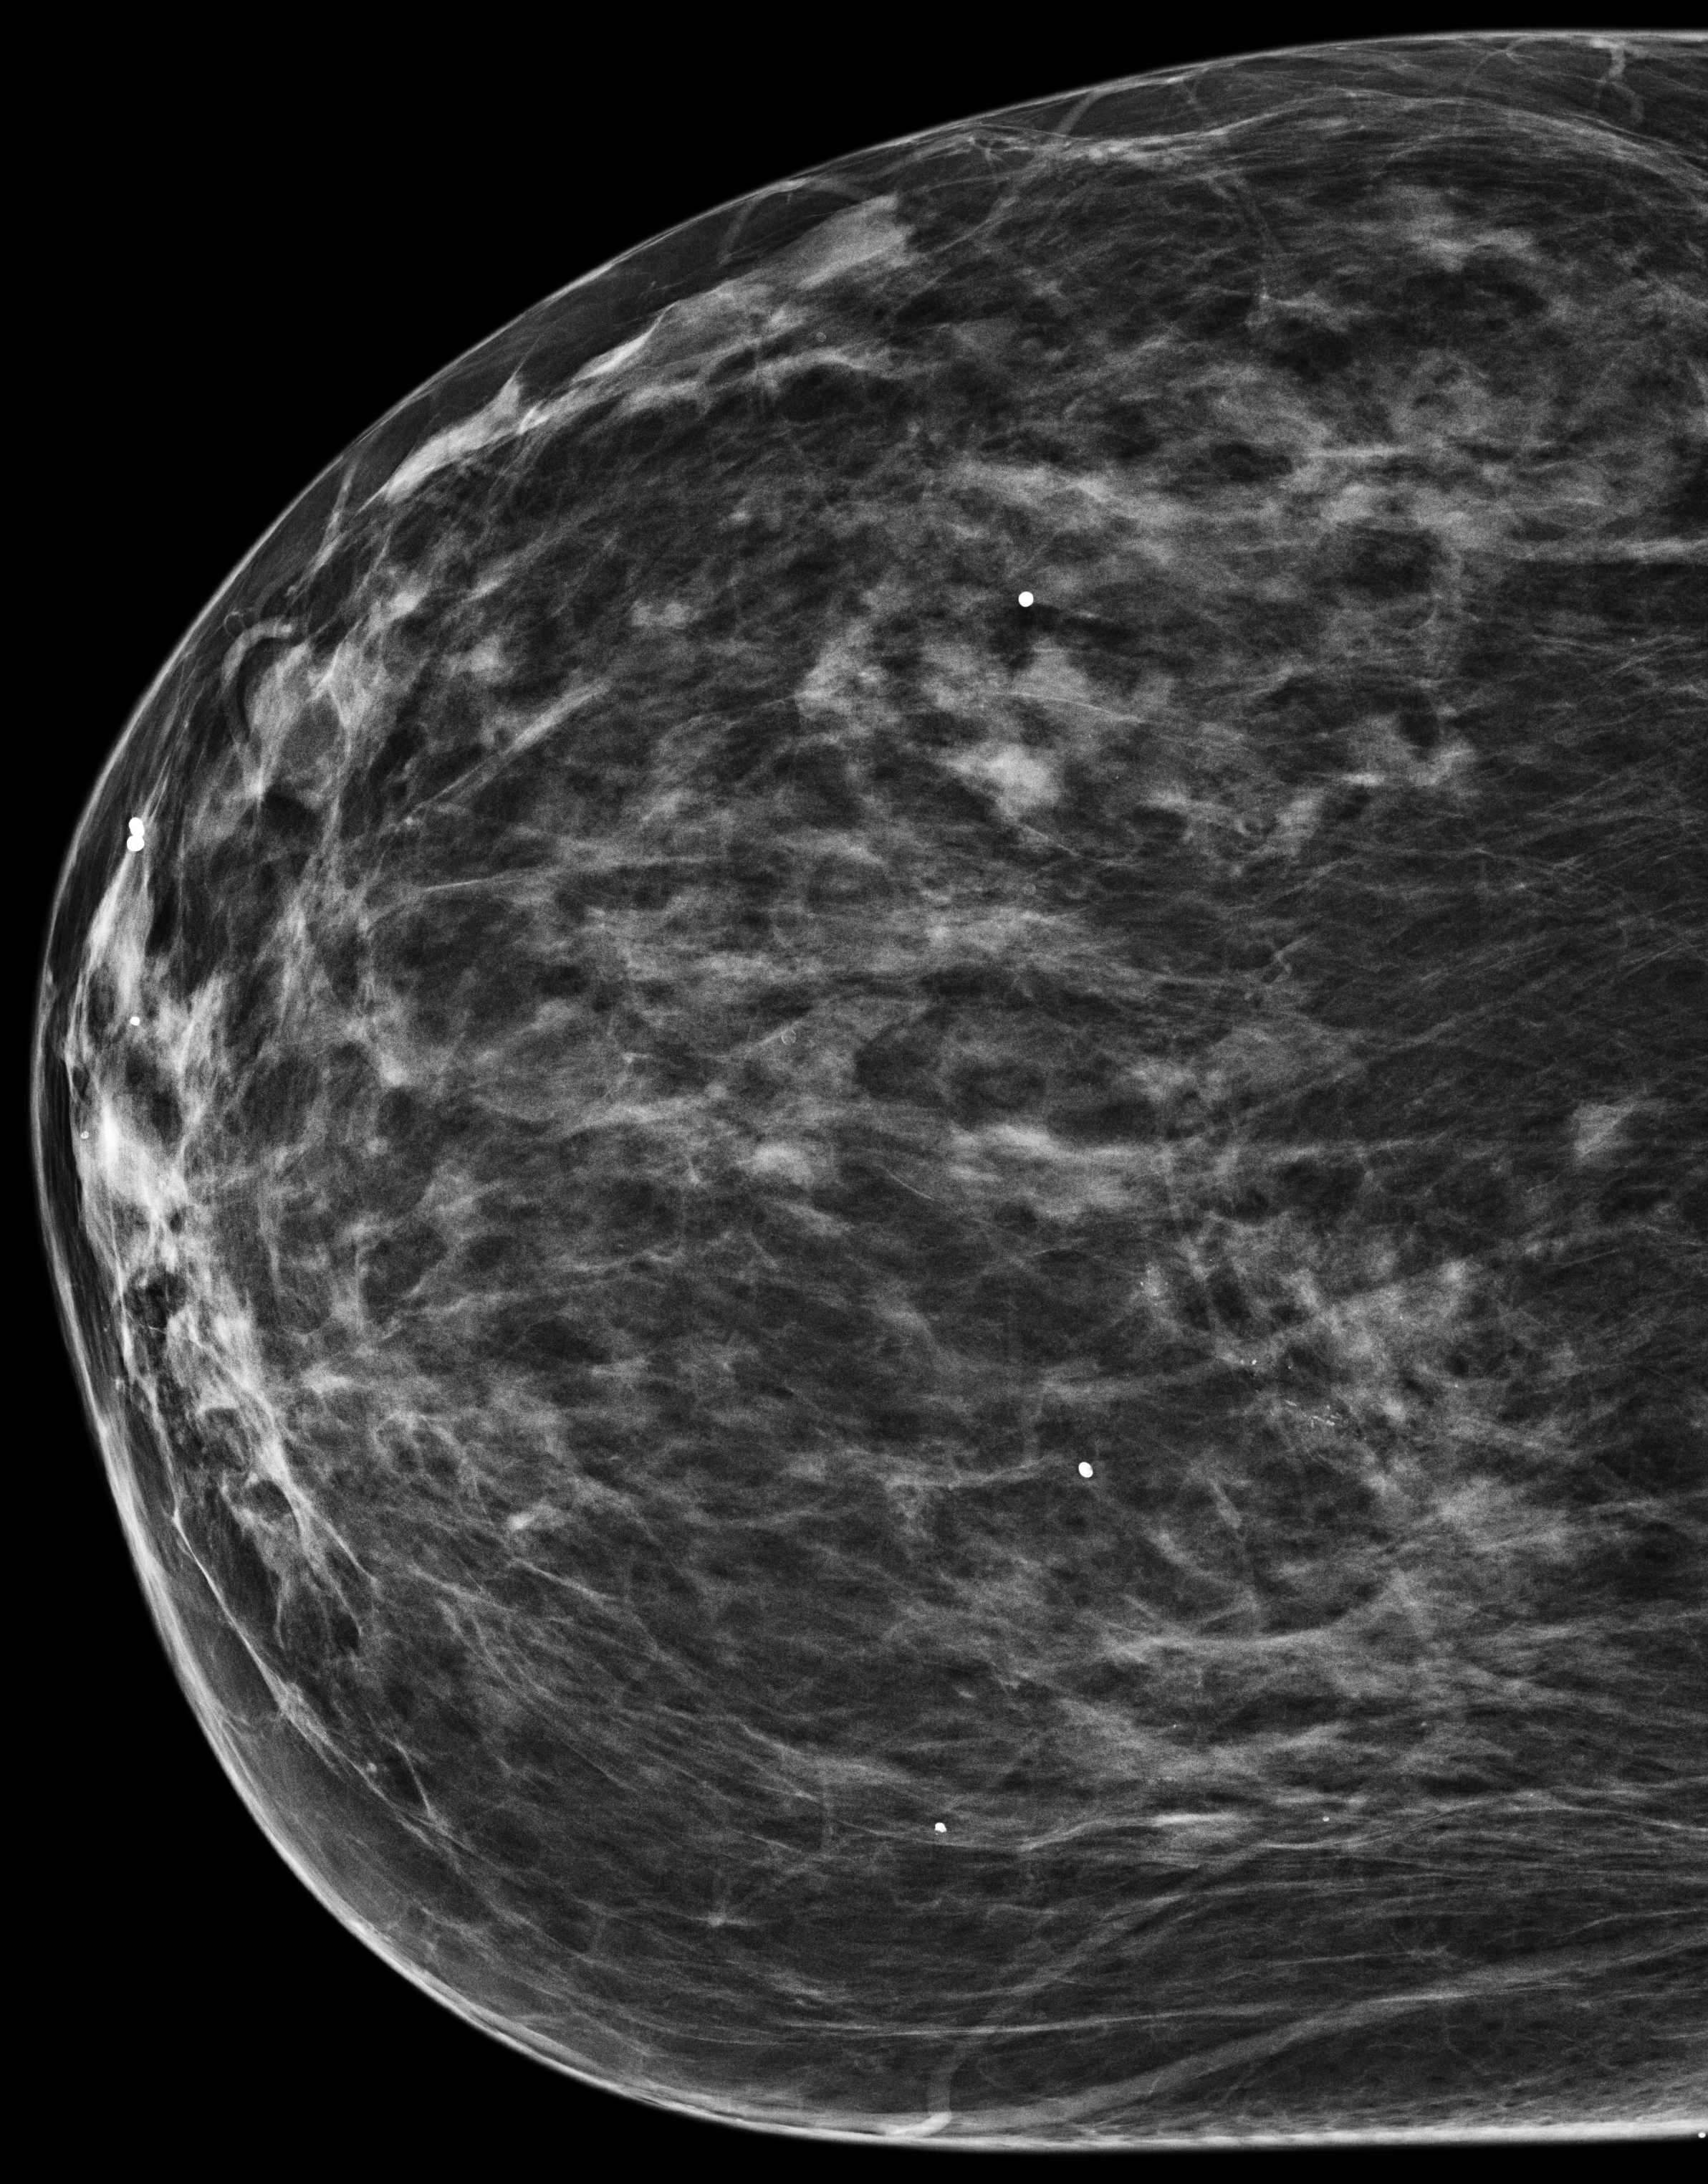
Right CC mammogram.
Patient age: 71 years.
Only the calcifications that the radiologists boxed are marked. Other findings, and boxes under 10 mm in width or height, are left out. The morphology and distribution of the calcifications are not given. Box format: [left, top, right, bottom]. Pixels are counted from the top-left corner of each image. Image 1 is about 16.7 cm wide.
{"image": 1, "finding": "calcifications", "boxes": [[1187, 1309, 1406, 1452]], "box_sizes": ["21 x 14 mm"]}
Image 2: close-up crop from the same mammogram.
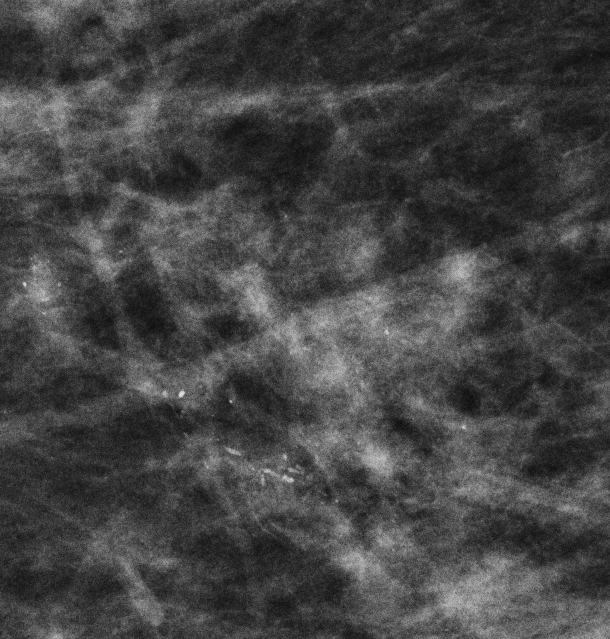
{"image": 2, "finding": "calcifications", "boxes": [[88, 320, 394, 519]]}